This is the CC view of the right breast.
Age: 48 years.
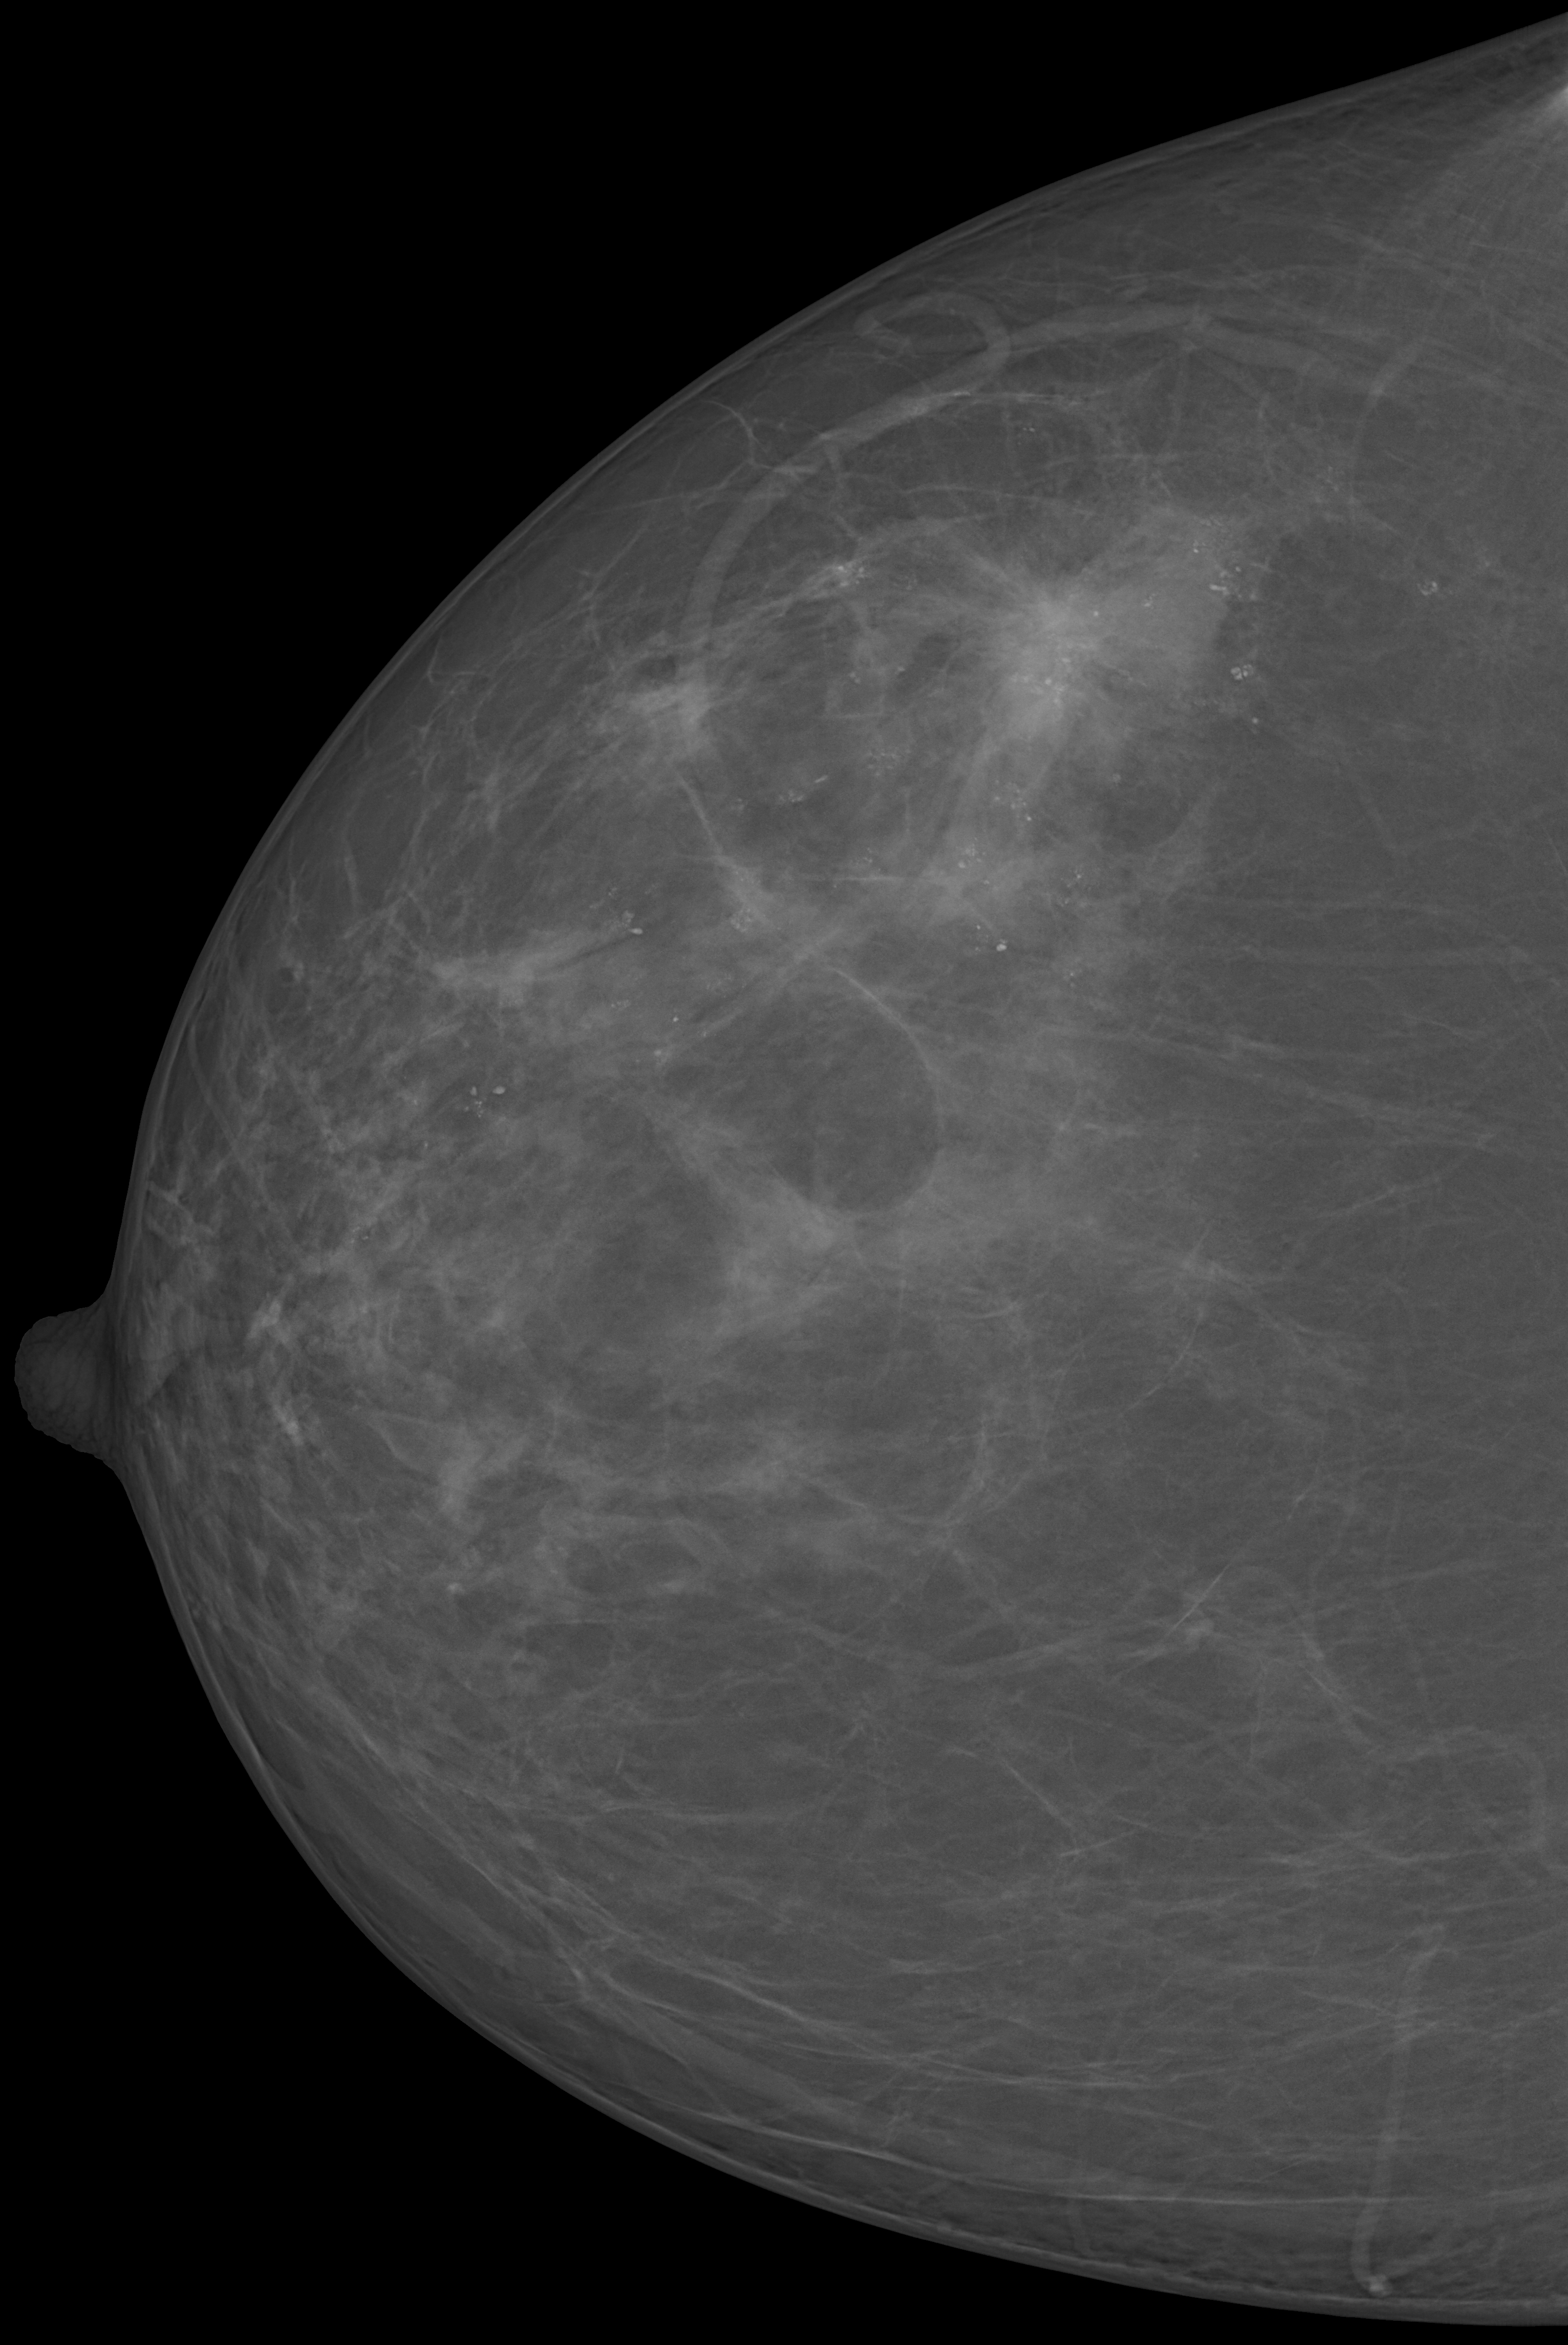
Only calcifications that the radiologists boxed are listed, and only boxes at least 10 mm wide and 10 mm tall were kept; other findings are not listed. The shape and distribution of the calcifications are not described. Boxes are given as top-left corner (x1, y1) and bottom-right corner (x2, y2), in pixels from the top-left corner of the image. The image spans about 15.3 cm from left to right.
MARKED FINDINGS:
In the image, one box marks microcalcifications, at (x1=320, y1=489, x2=1331, y2=1332).
Size of the box: about 99 x 82 mm (width x height).